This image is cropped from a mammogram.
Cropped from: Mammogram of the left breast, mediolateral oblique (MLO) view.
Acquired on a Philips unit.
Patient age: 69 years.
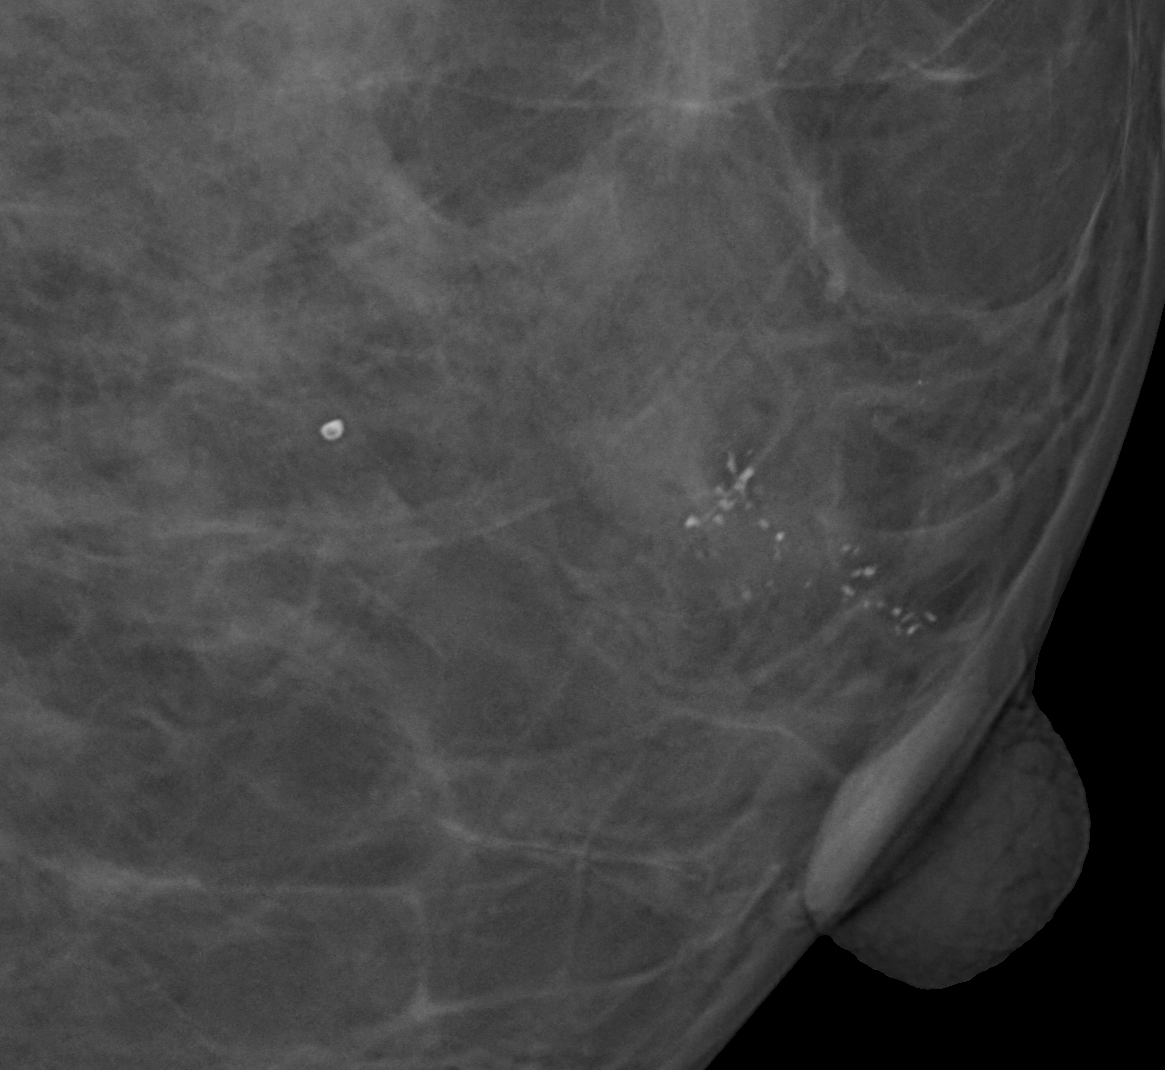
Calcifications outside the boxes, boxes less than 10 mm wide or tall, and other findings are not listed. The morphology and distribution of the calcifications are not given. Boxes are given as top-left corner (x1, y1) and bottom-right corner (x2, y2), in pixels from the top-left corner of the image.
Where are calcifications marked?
Calcifications are marked (one box): (x1=684, y1=438, x2=952, y2=664).